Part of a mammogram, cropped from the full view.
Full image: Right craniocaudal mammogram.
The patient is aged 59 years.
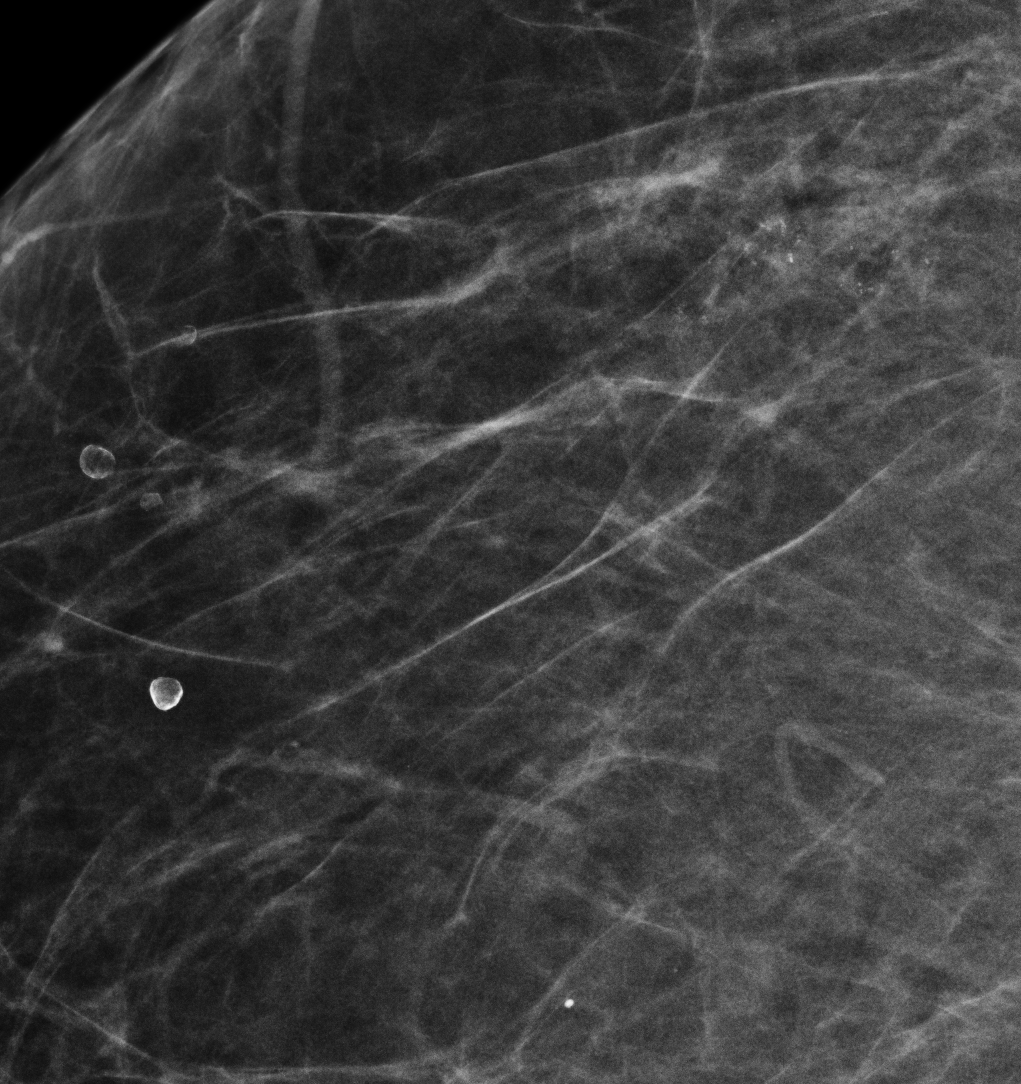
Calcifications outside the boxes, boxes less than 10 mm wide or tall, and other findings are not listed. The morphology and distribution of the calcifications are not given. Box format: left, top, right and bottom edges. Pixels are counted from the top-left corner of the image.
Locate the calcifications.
Calcifications are marked (one box): {"left": 603, "top": 183, "right": 986, "bottom": 333}.